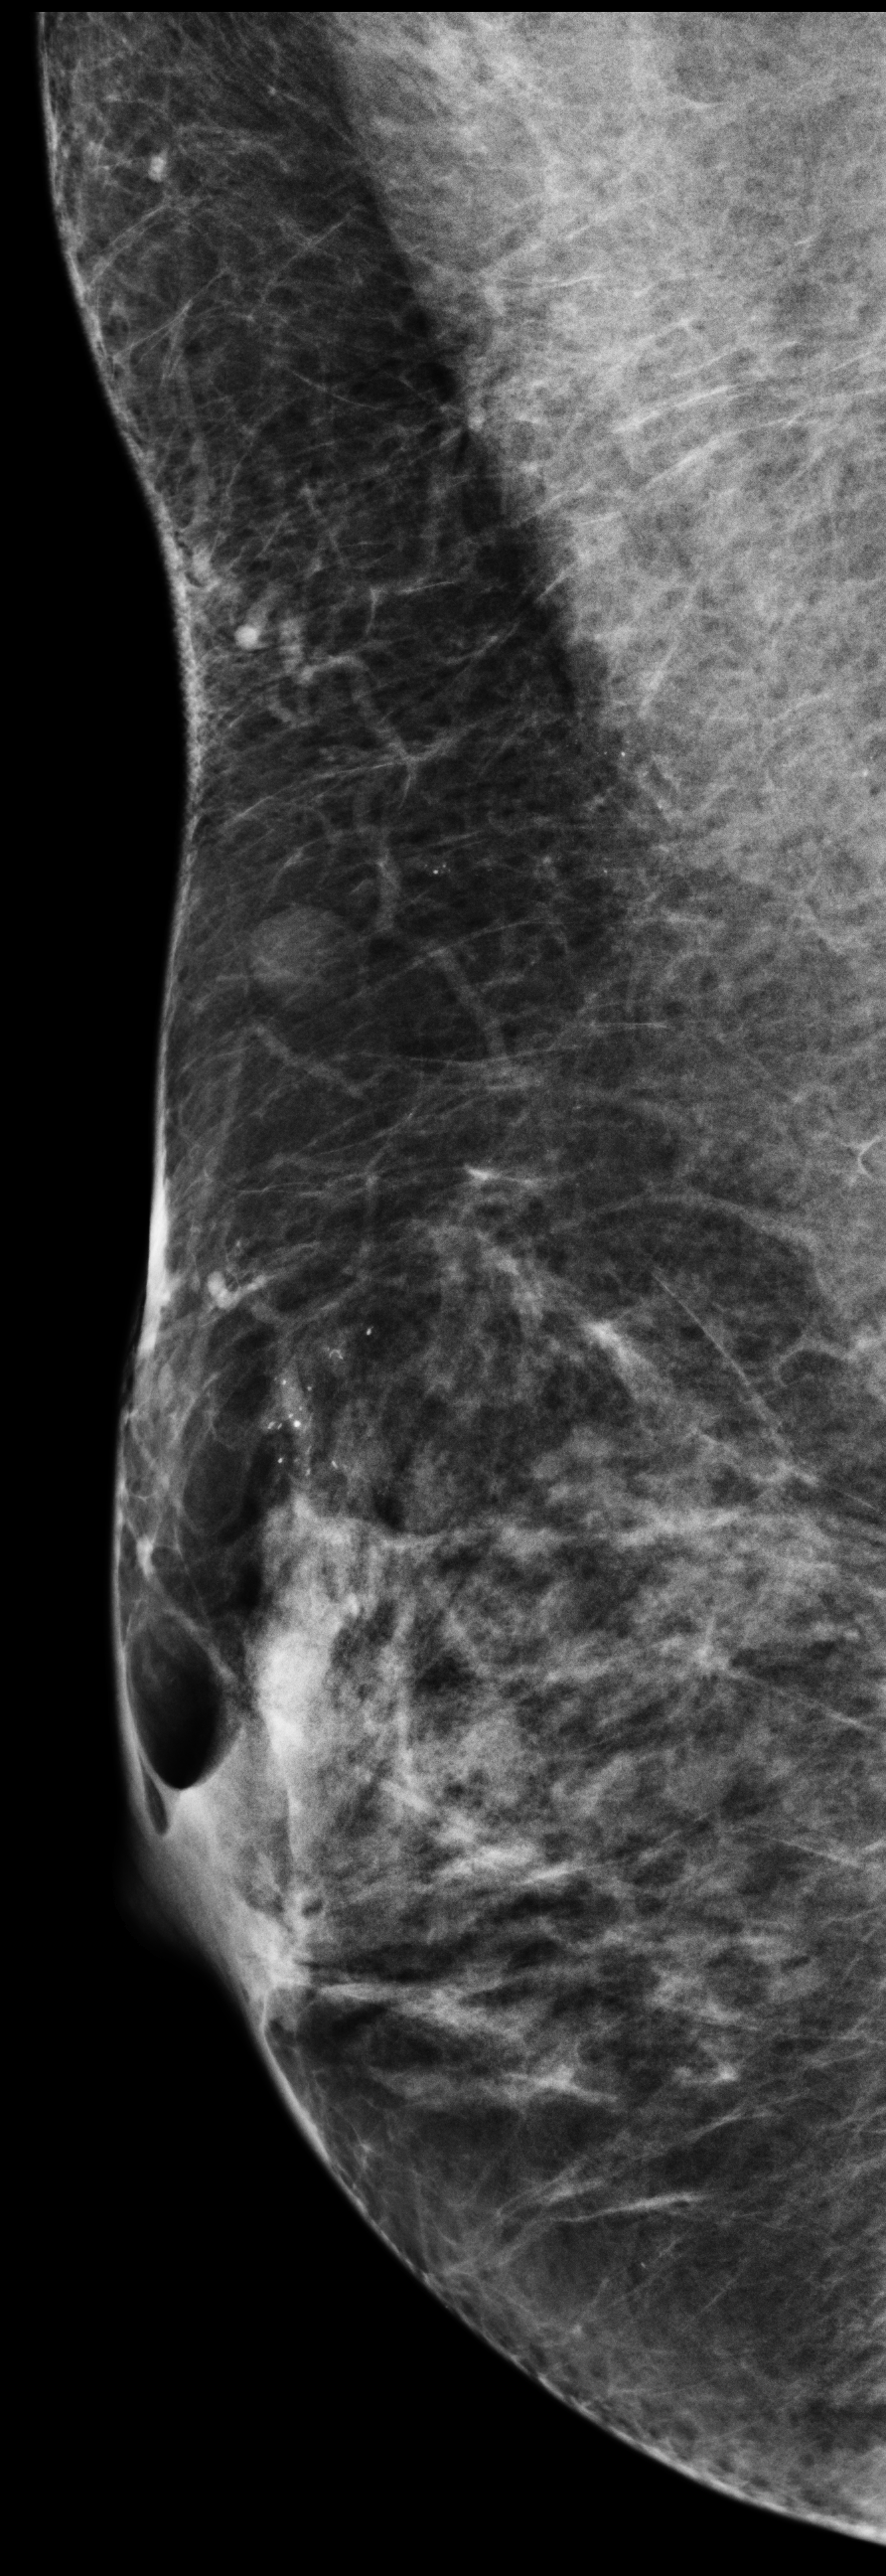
This is the mediolateral oblique view of the right breast.
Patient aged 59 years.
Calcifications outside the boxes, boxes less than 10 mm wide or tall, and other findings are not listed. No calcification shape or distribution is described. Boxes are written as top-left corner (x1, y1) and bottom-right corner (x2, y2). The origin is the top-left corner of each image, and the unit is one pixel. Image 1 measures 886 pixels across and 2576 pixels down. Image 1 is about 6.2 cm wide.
{"image": 1, "finding": "calcifications", "boxes": [{"x1": 268, "y1": 1283, "x2": 422, "y2": 1529}], "box_sizes": ["11 x 17 mm"]}
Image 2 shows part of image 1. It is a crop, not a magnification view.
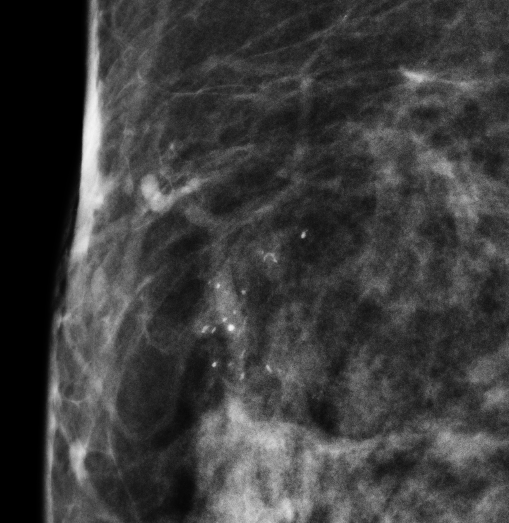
{"image": 2, "finding": "calcifications", "boxes": [{"x1": 202, "y1": 186, "x2": 357, "y2": 434}]}